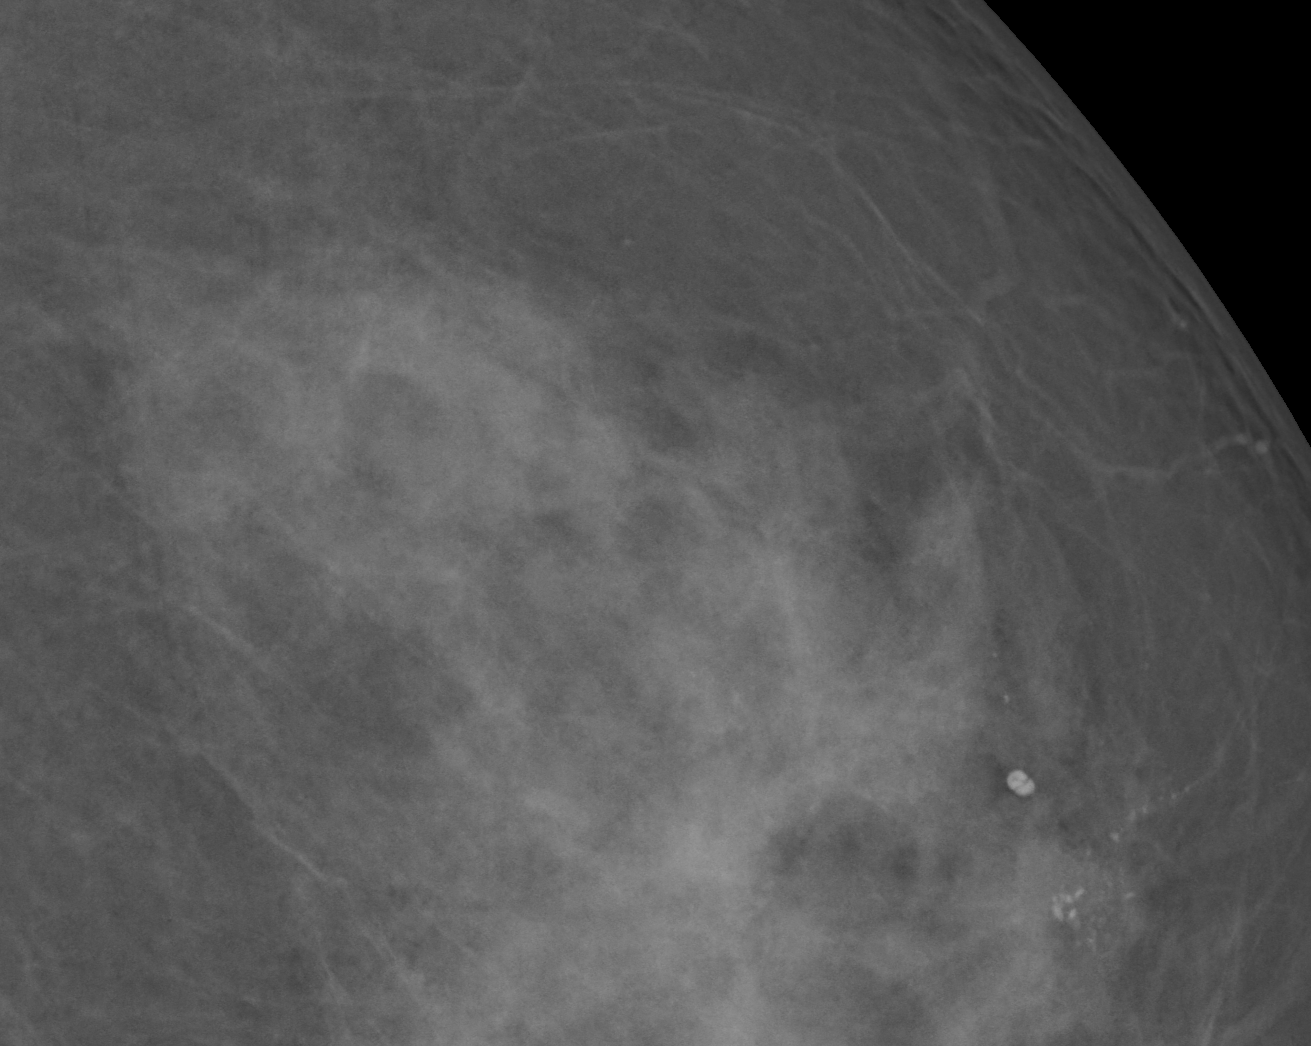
Part of a mammogram, cropped from the full view.
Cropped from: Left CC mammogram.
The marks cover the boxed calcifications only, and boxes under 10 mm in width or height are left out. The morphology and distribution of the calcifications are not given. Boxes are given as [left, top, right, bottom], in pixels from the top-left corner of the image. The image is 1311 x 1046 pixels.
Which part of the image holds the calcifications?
The radiologists marked microcalcifications: [1015, 761, 1217, 965].